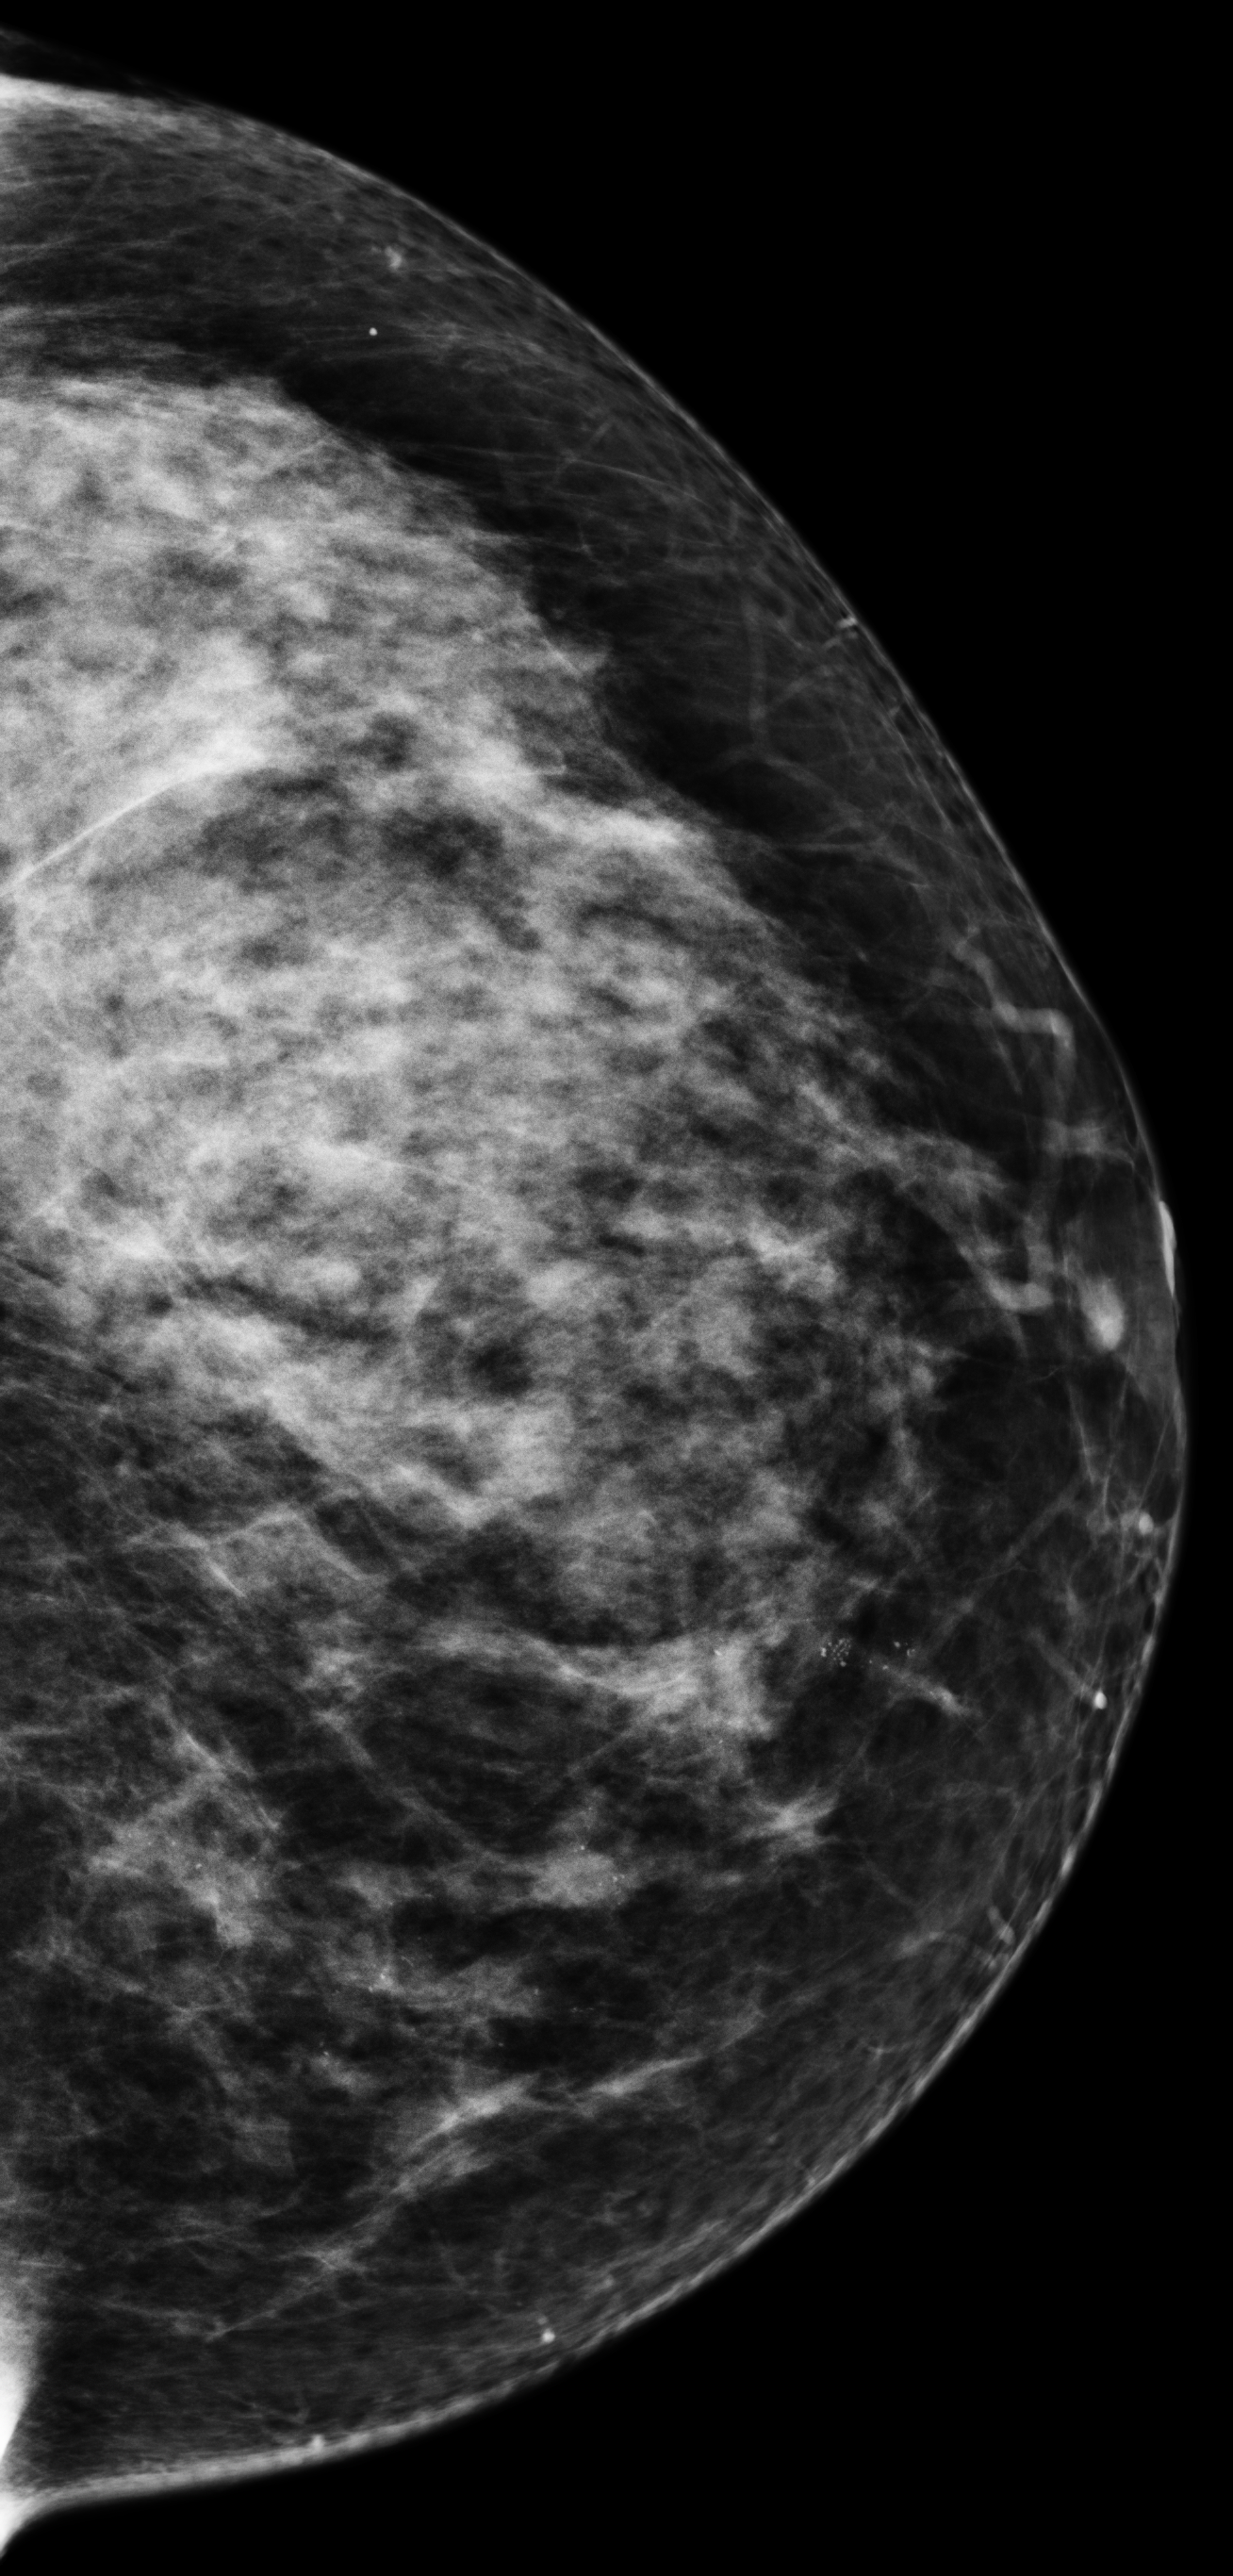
Left CC mammogram.
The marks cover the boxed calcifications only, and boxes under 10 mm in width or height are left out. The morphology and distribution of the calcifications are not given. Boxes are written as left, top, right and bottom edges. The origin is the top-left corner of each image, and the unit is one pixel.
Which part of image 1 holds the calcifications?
In image 1, one box marks calcifications, at (left=78, top=1610, right=957, bottom=2072).
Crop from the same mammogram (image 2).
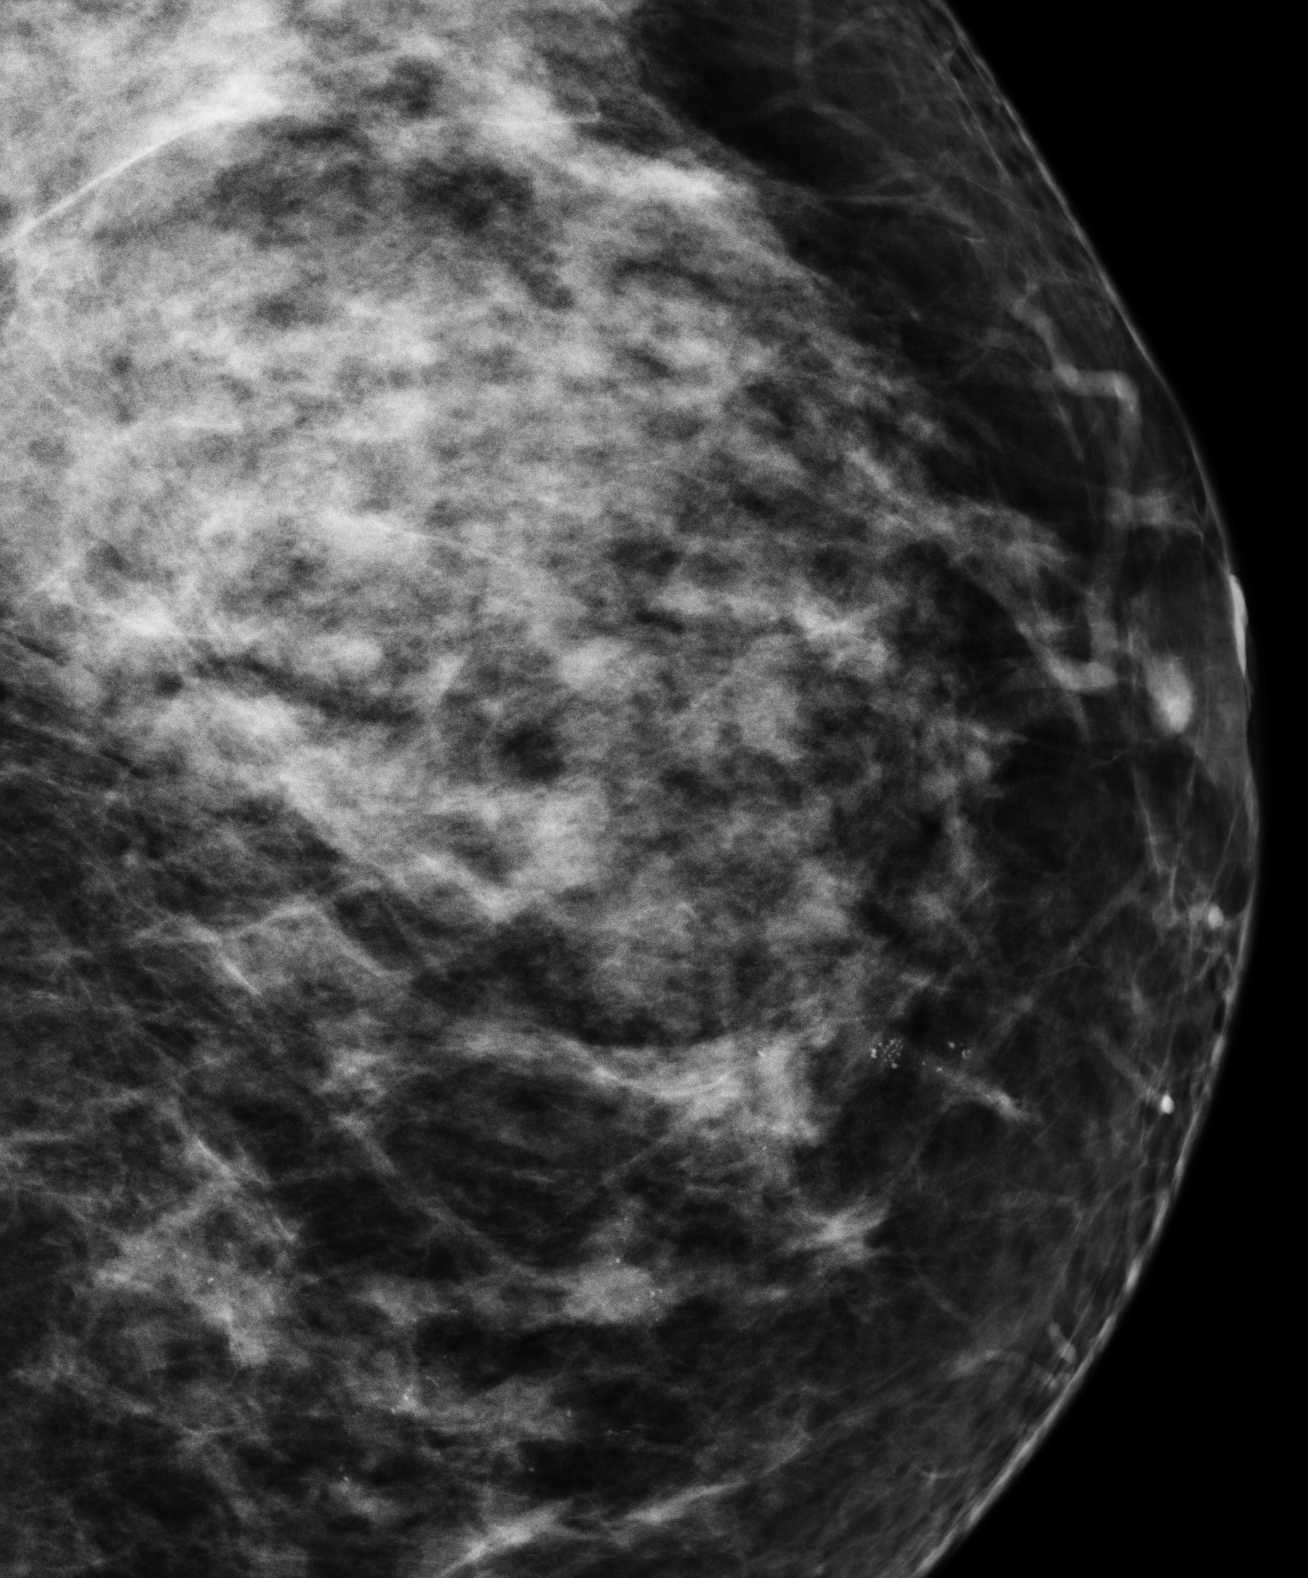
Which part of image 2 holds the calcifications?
Marked in image 2: calcifications, at (left=83, top=1008, right=1015, bottom=1498).